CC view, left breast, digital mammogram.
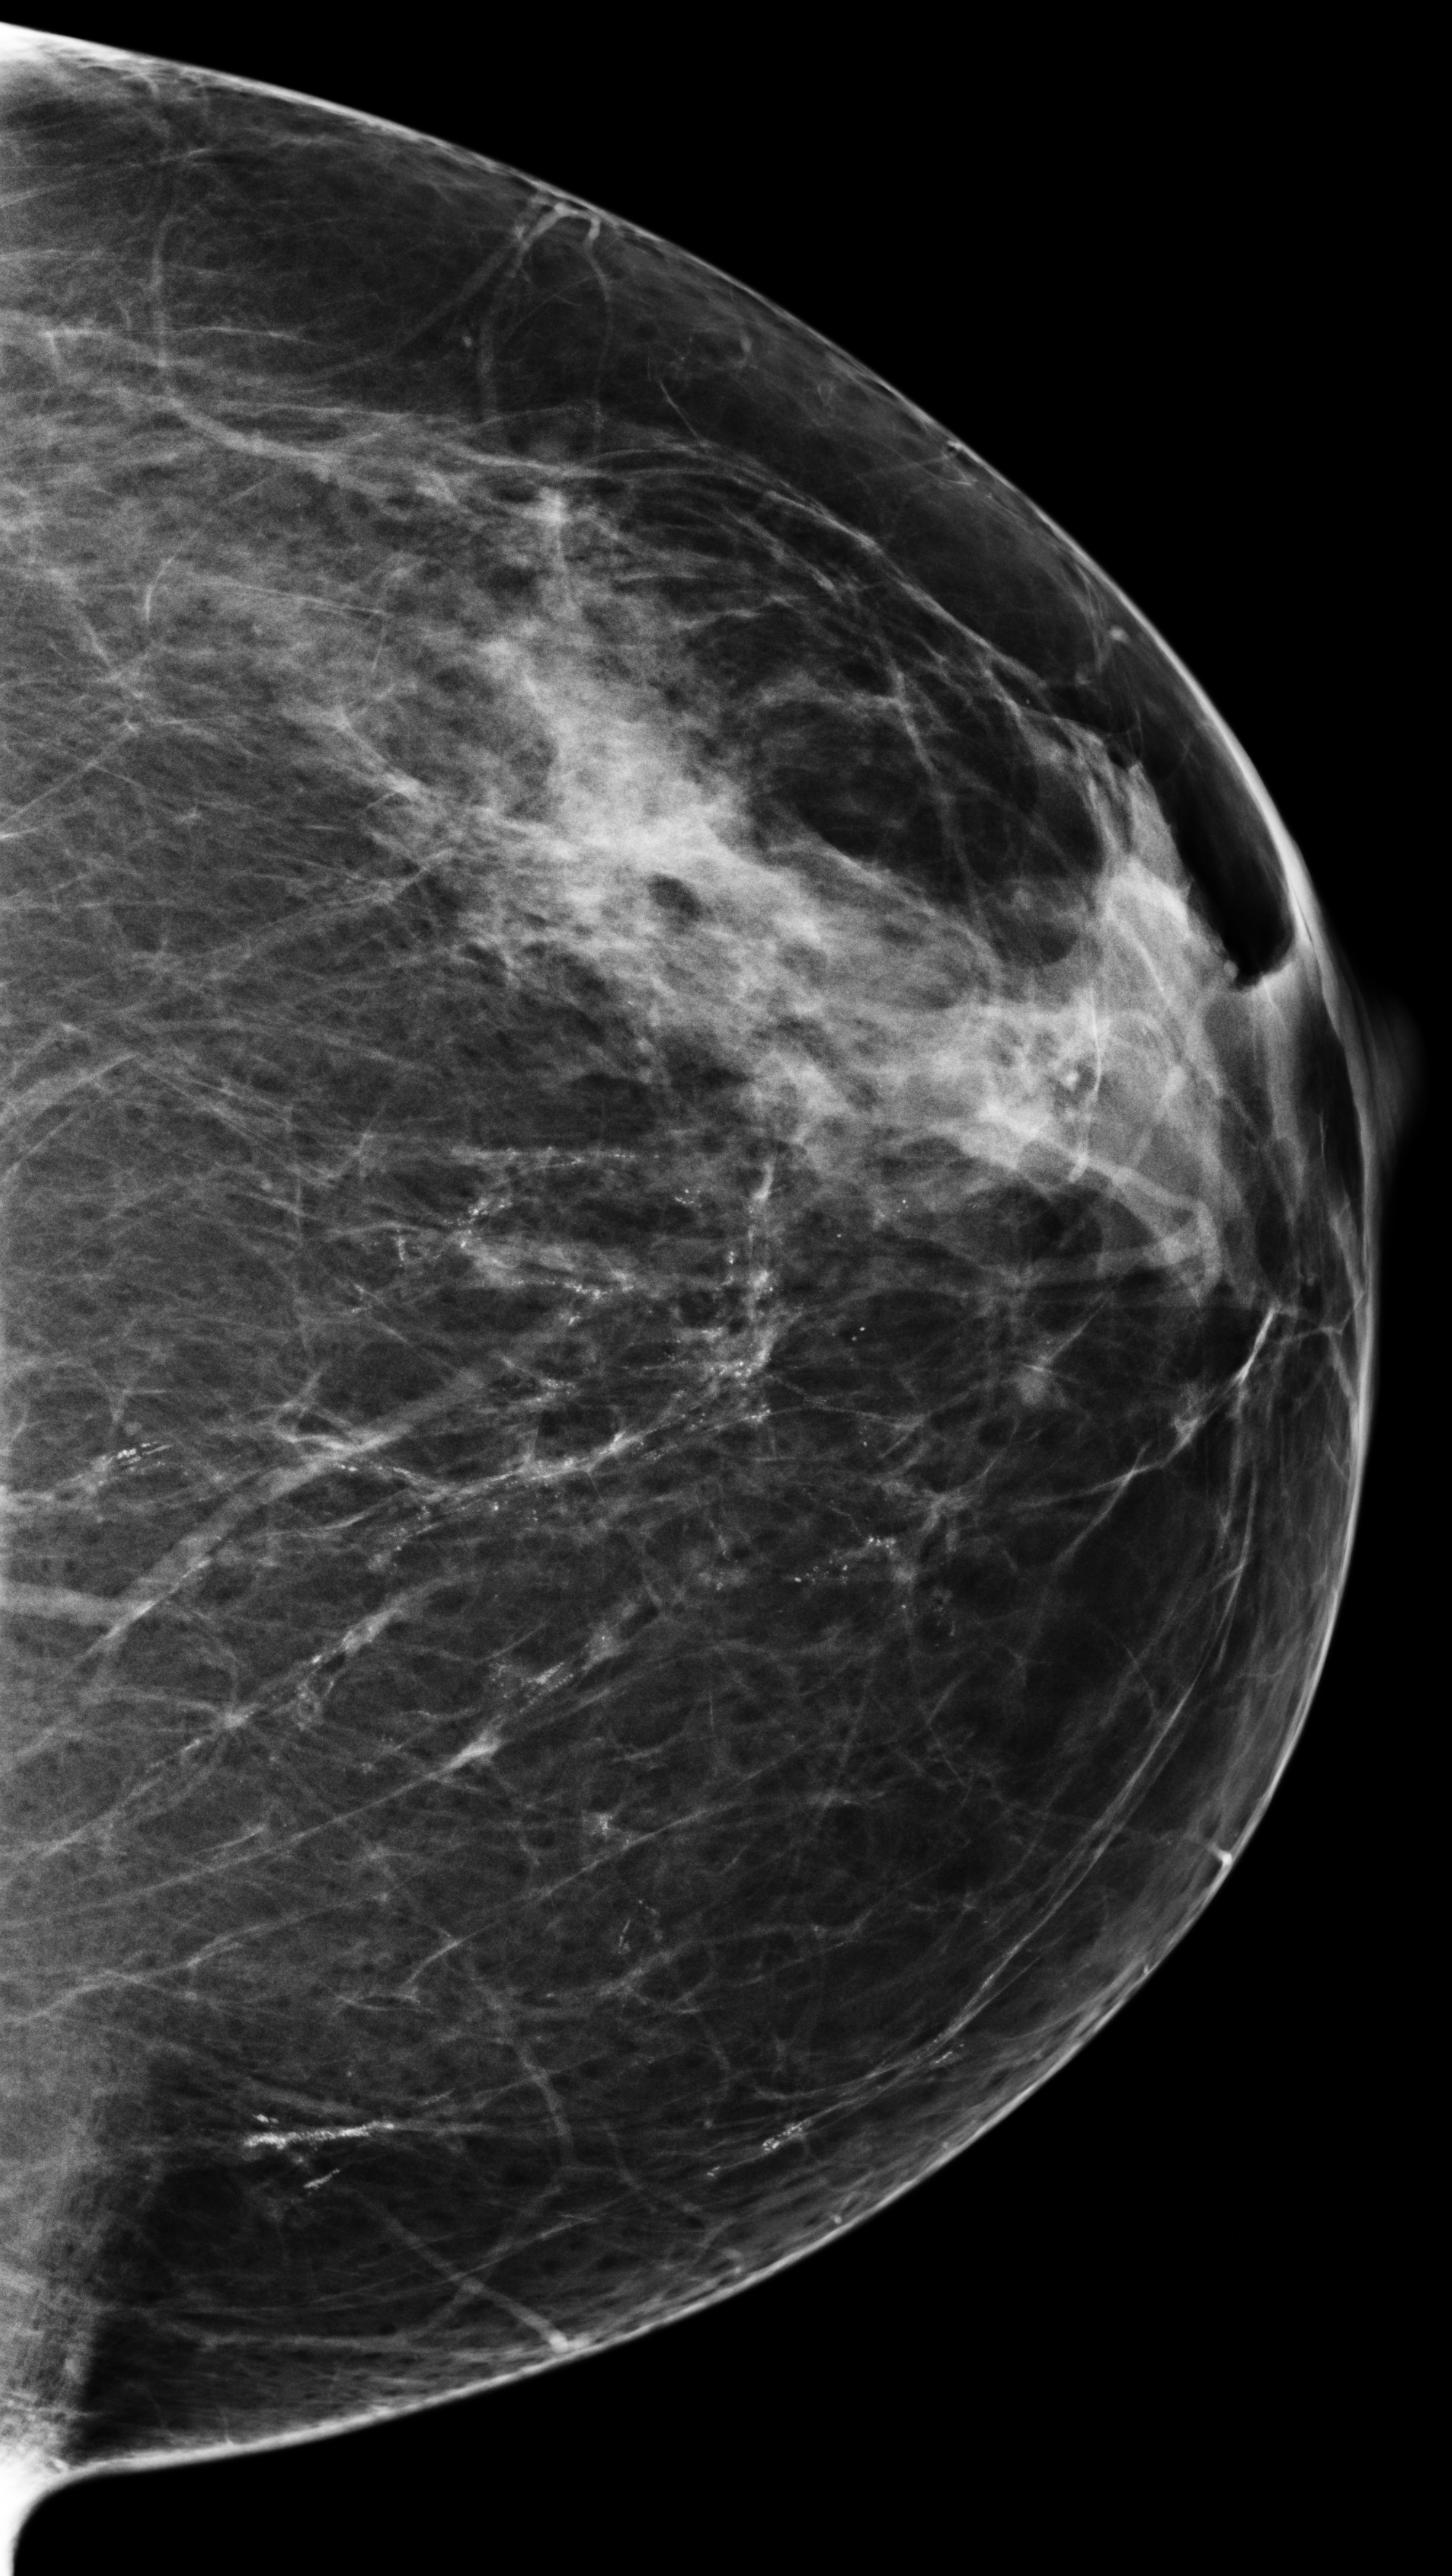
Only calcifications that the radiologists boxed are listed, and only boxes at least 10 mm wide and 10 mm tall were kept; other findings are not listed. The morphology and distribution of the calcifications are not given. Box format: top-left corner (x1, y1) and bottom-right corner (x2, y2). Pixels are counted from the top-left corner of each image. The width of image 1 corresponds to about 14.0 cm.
Marked calcifications in image 1: {"x1": 37, "y1": 1337, "x2": 225, "y2": 1673}; {"x1": 609, "y1": 1115, "x2": 919, "y2": 1480}
Box sizes (width x height): about 18 x 32 mm; 30 x 35 mm
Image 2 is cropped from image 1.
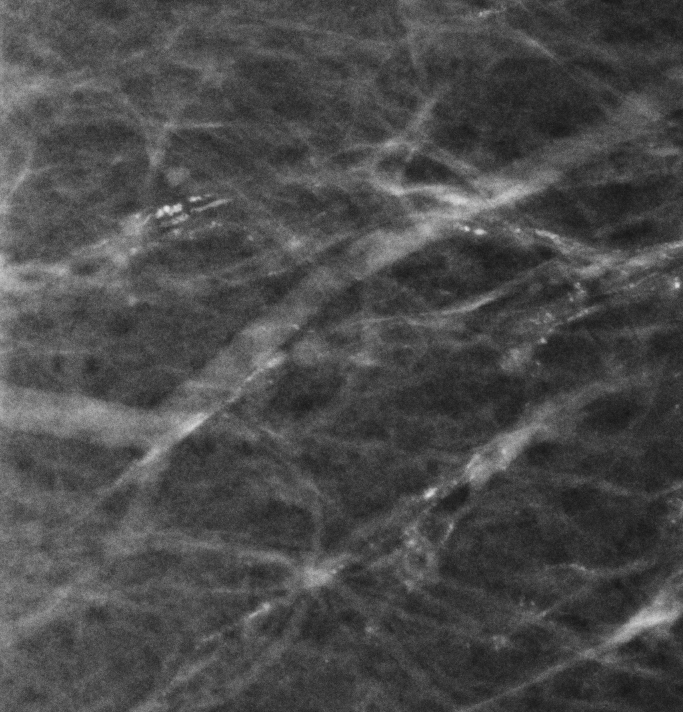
Marked calcifications in image 2: {"x1": 46, "y1": 51, "x2": 304, "y2": 512}
Image 2 contains the first of the boxes listed for image 1.
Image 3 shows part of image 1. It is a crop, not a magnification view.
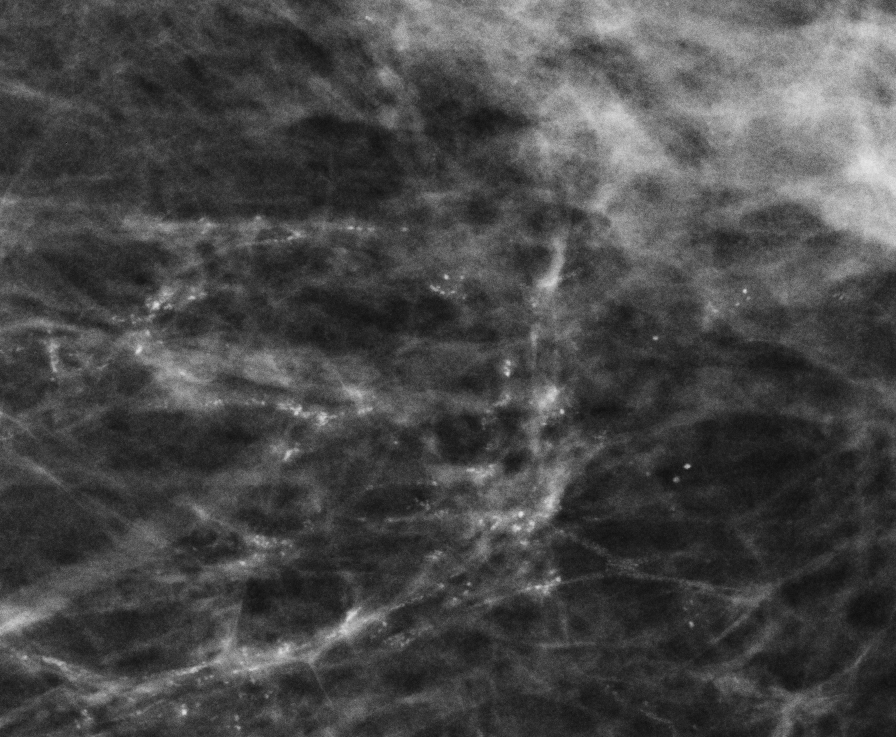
Marked calcifications in image 3: {"x1": 339, "y1": 172, "x2": 765, "y2": 674}
Image 3 contains the second of the boxes listed for image 1.